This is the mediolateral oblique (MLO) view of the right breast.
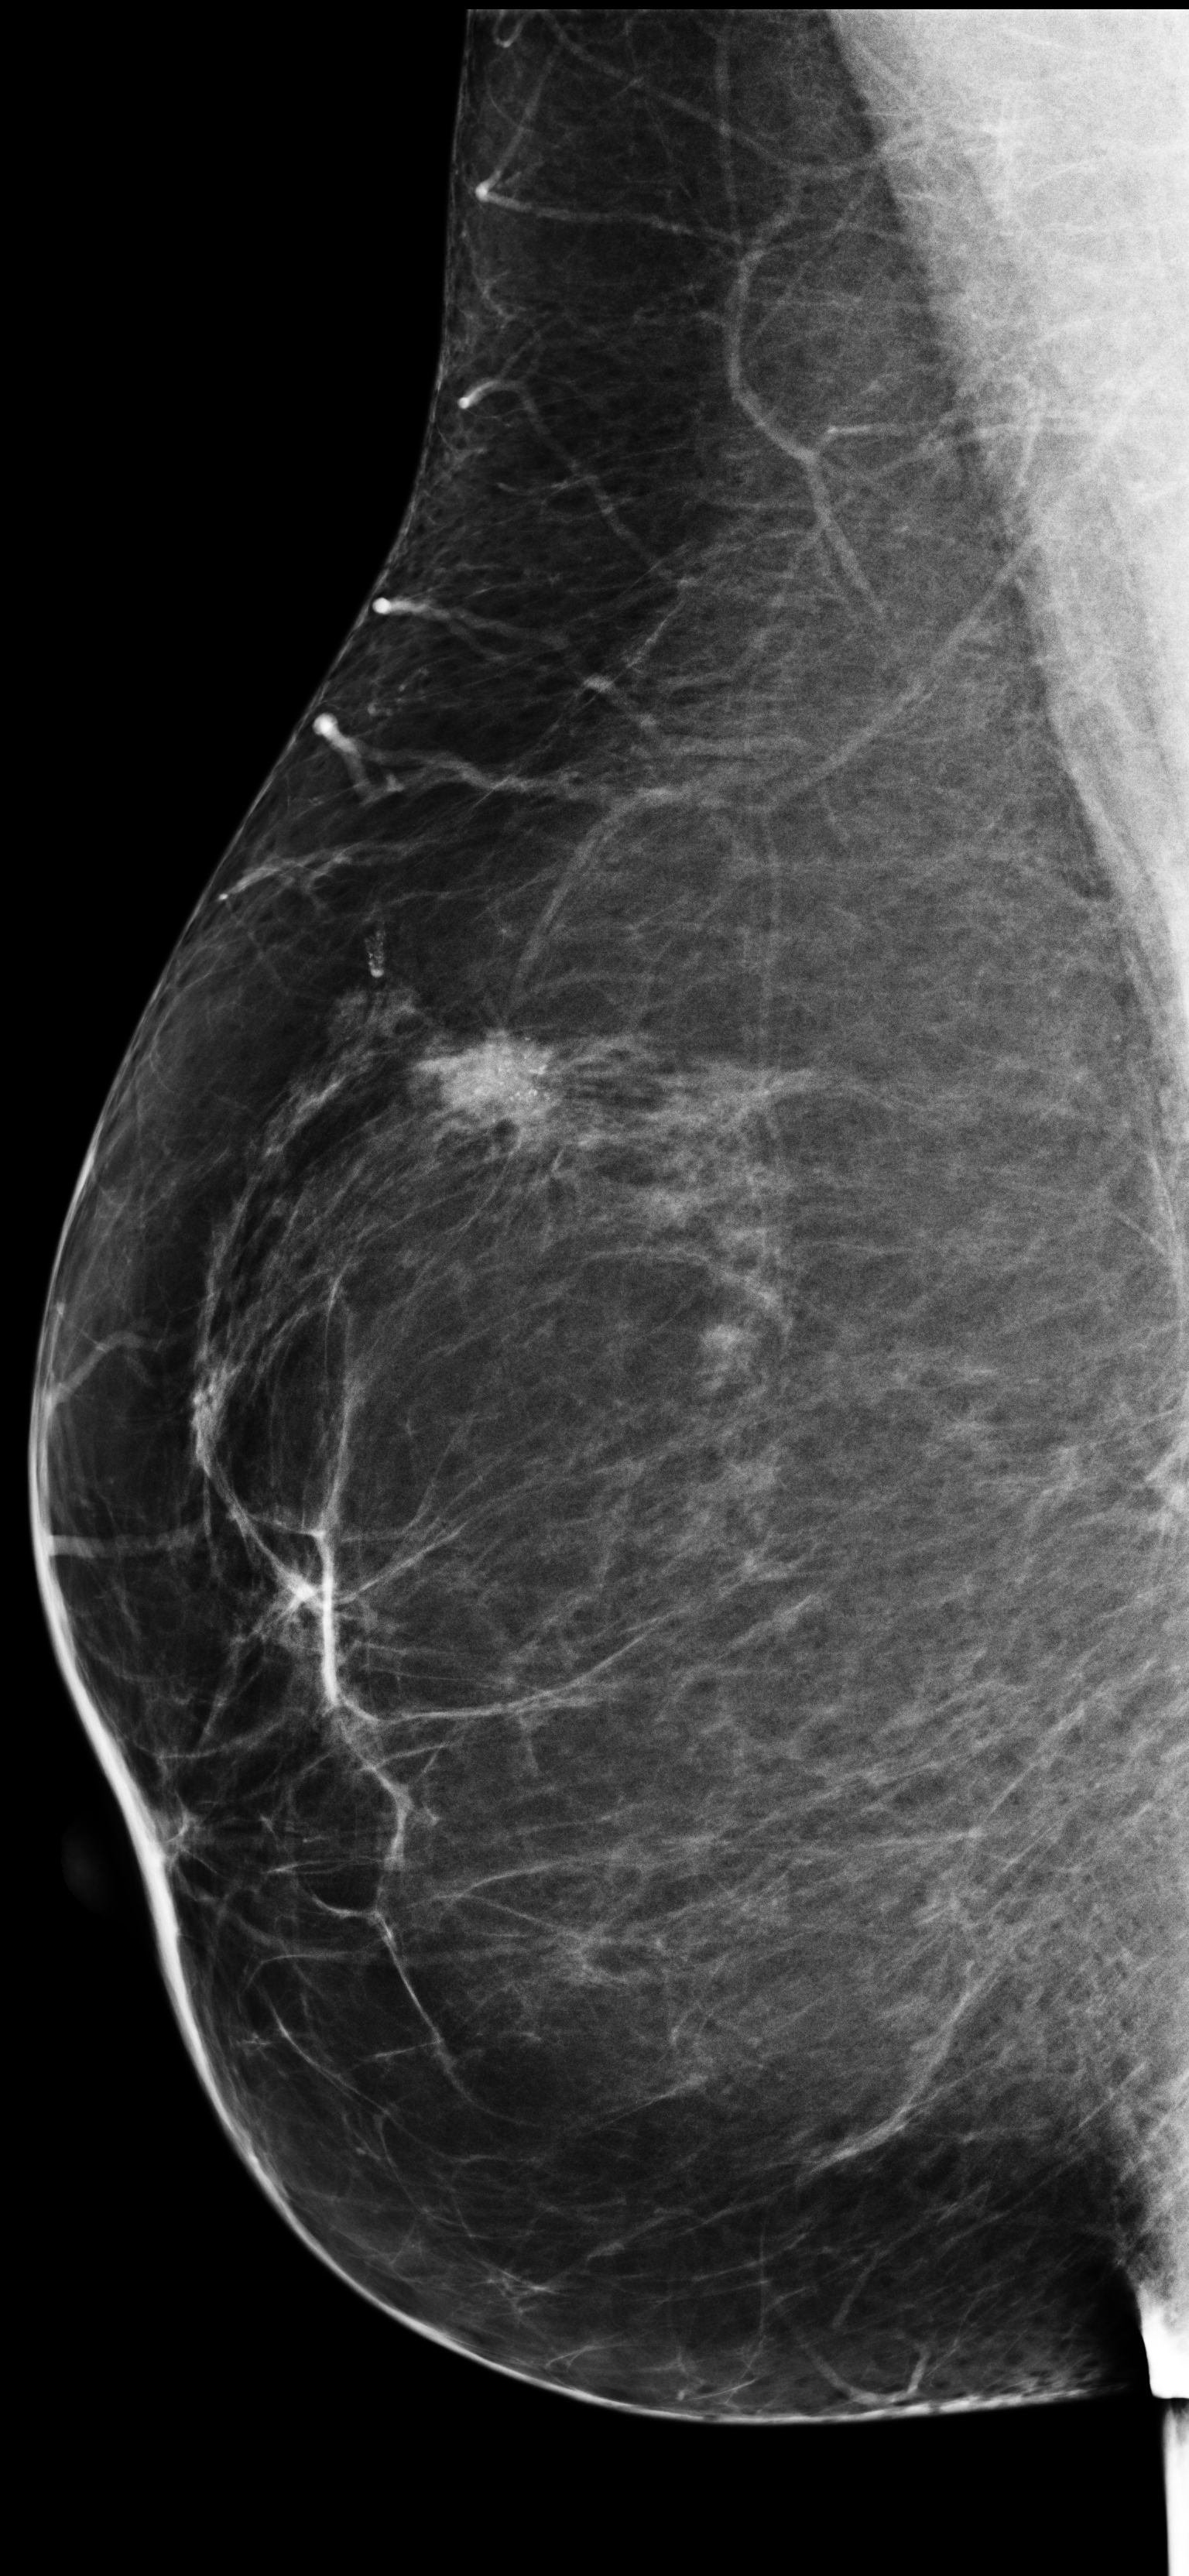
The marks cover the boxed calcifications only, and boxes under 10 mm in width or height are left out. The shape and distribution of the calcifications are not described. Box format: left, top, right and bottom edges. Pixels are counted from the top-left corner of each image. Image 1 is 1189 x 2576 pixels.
Marked calcifications in image 1: (left=416, top=1019, right=570, bottom=1140)
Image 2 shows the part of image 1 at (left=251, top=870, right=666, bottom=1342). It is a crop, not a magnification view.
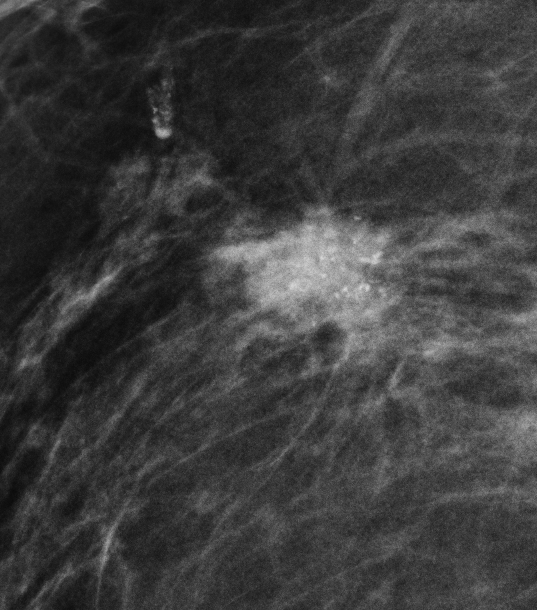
Marked calcifications in image 2: (left=214, top=193, right=412, bottom=349)